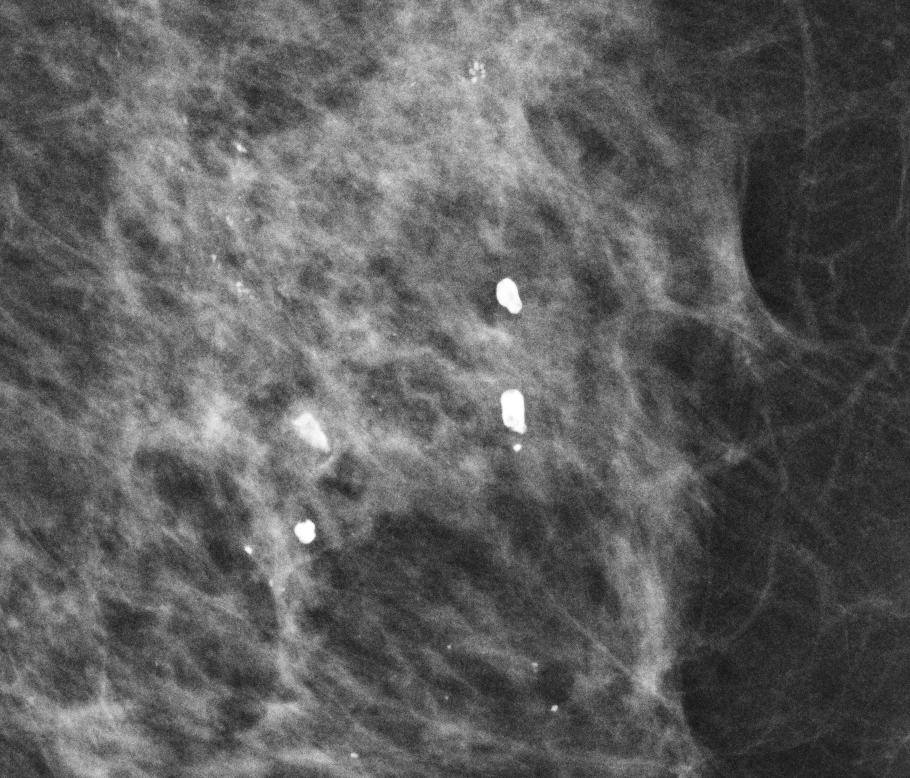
Close-up crop from a mammogram.
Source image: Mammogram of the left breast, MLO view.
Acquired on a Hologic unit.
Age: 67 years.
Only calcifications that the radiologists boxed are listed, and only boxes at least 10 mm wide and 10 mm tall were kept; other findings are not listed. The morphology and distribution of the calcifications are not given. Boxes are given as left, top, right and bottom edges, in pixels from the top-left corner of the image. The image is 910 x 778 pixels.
The radiologists marked calcifications: {"left": 110, "top": 116, "right": 319, "bottom": 325}.